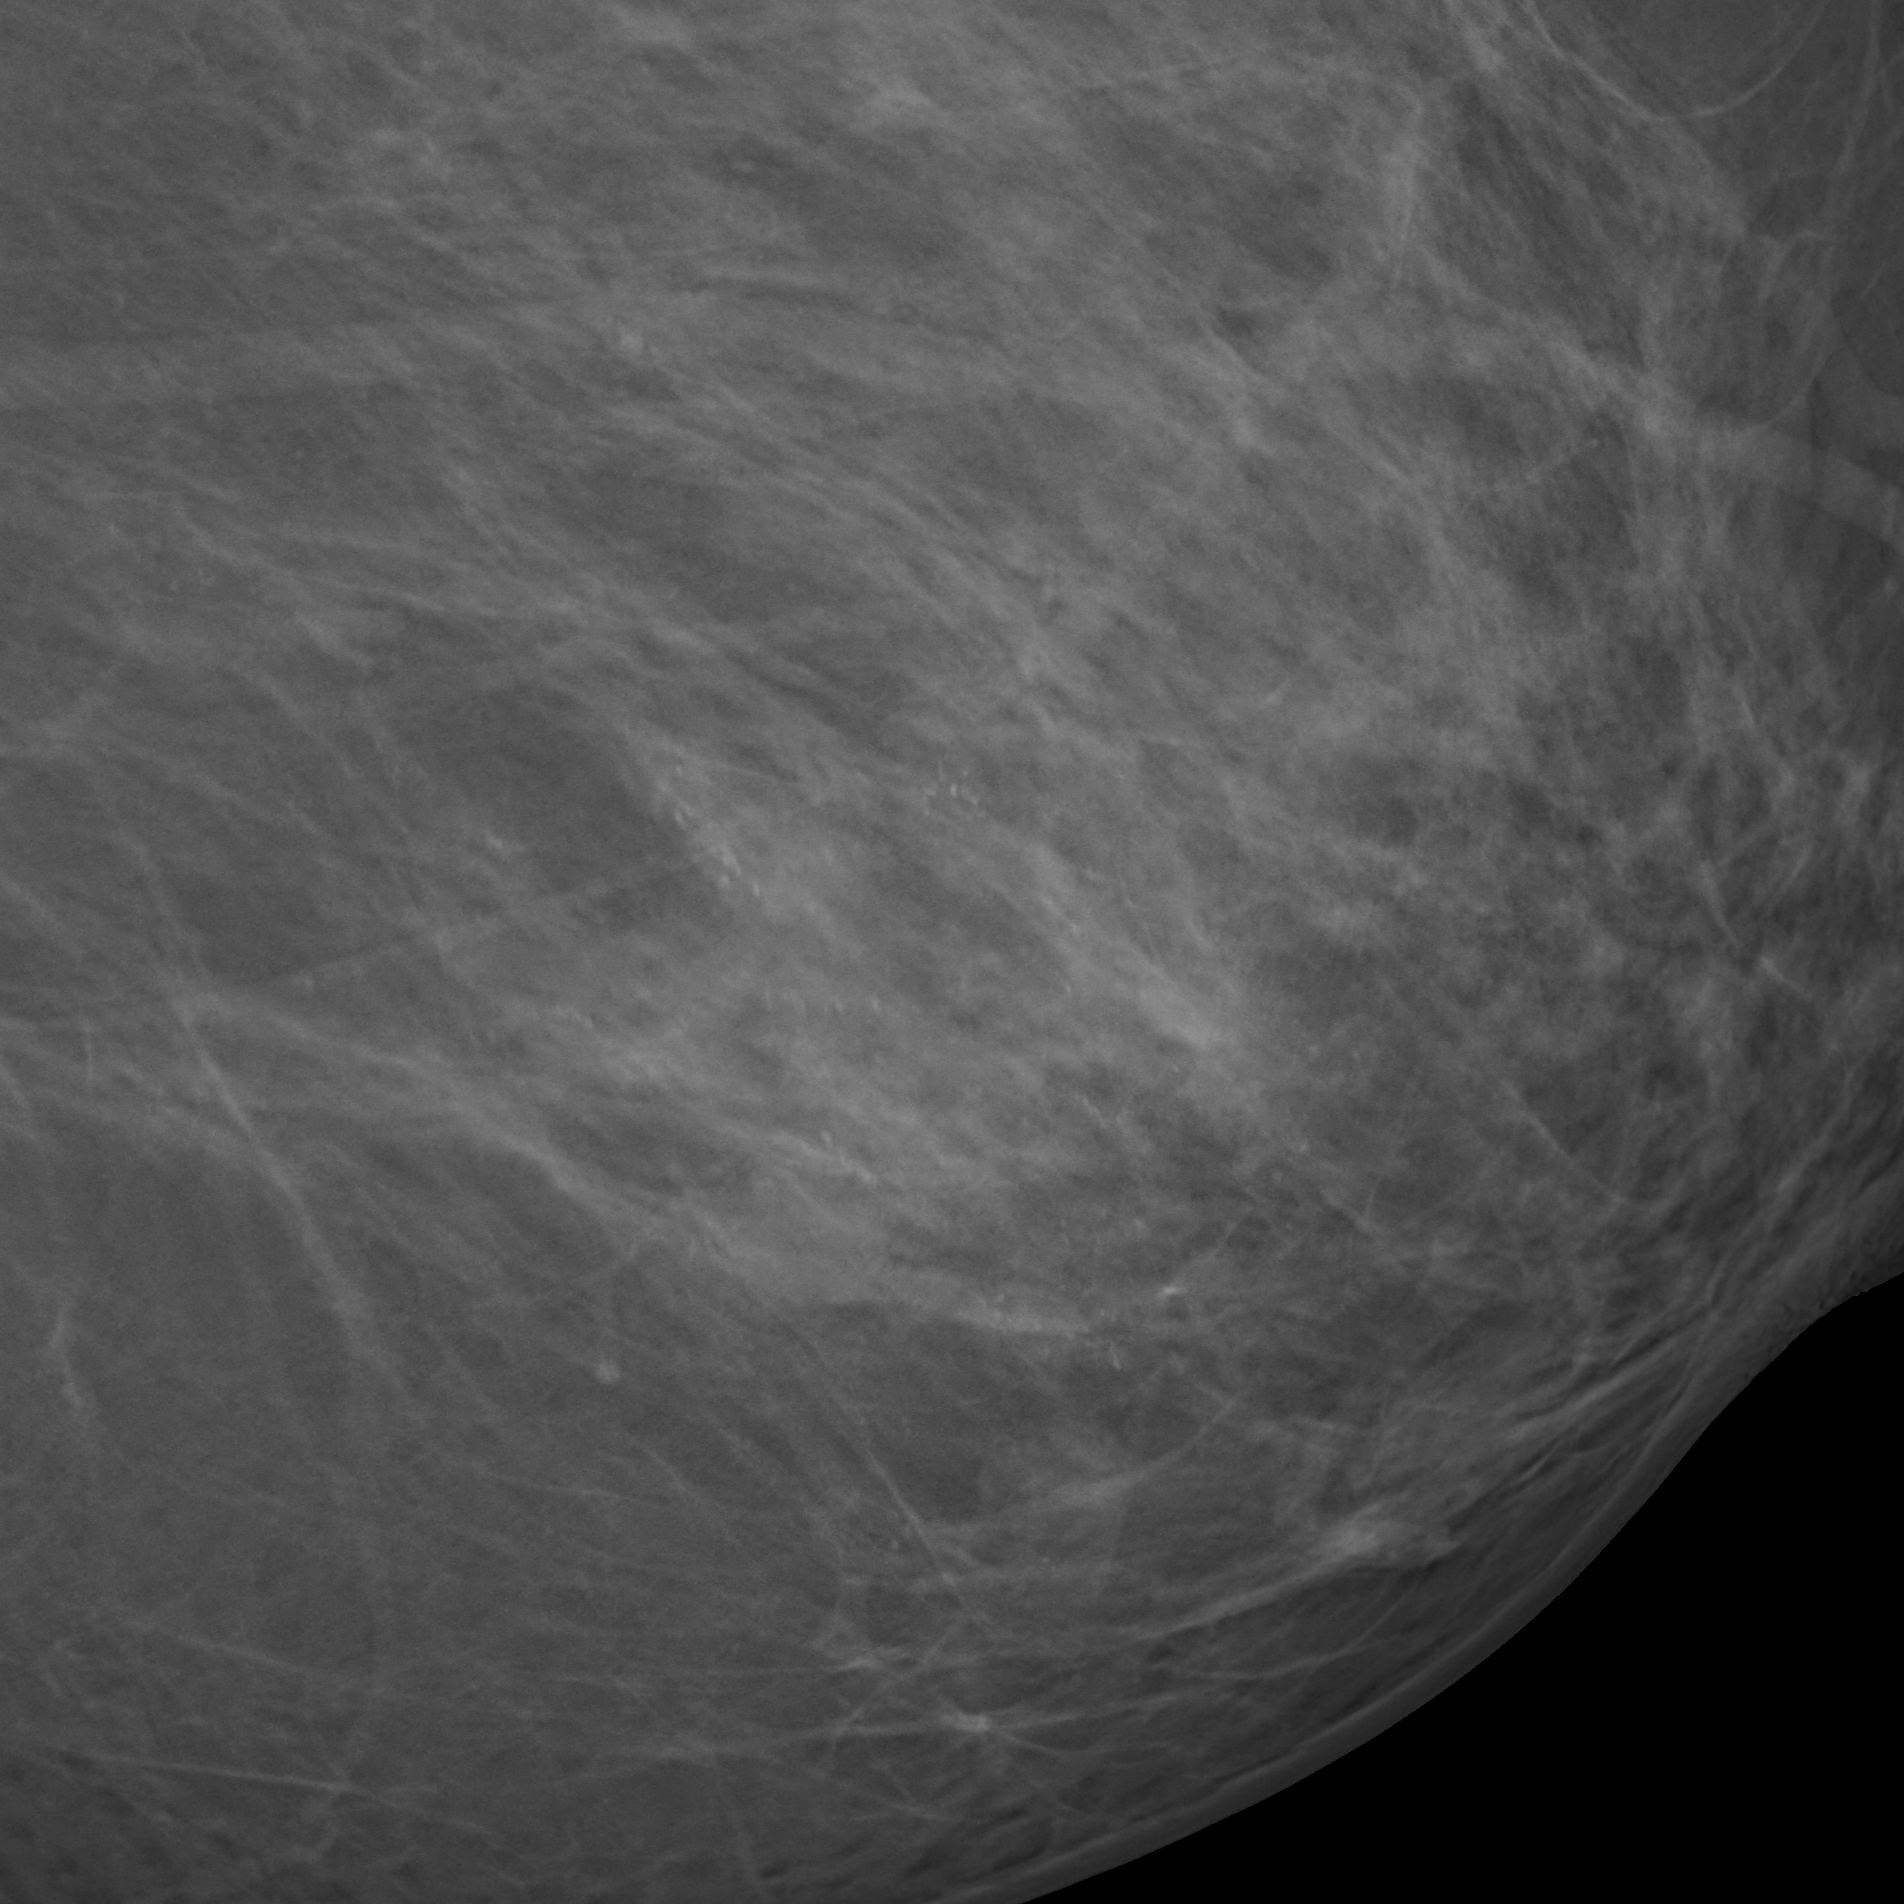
Cropped detail of a digital mammogram.
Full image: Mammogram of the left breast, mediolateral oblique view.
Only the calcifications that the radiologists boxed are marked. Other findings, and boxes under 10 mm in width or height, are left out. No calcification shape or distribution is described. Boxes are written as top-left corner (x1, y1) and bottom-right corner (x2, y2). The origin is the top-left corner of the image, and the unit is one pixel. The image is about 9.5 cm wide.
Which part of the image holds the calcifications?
Microcalcifications are marked (one box): (x1=429, y1=704, x2=1391, y2=1573).
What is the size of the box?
Size of the box: about 48 x 43 mm (width x height).